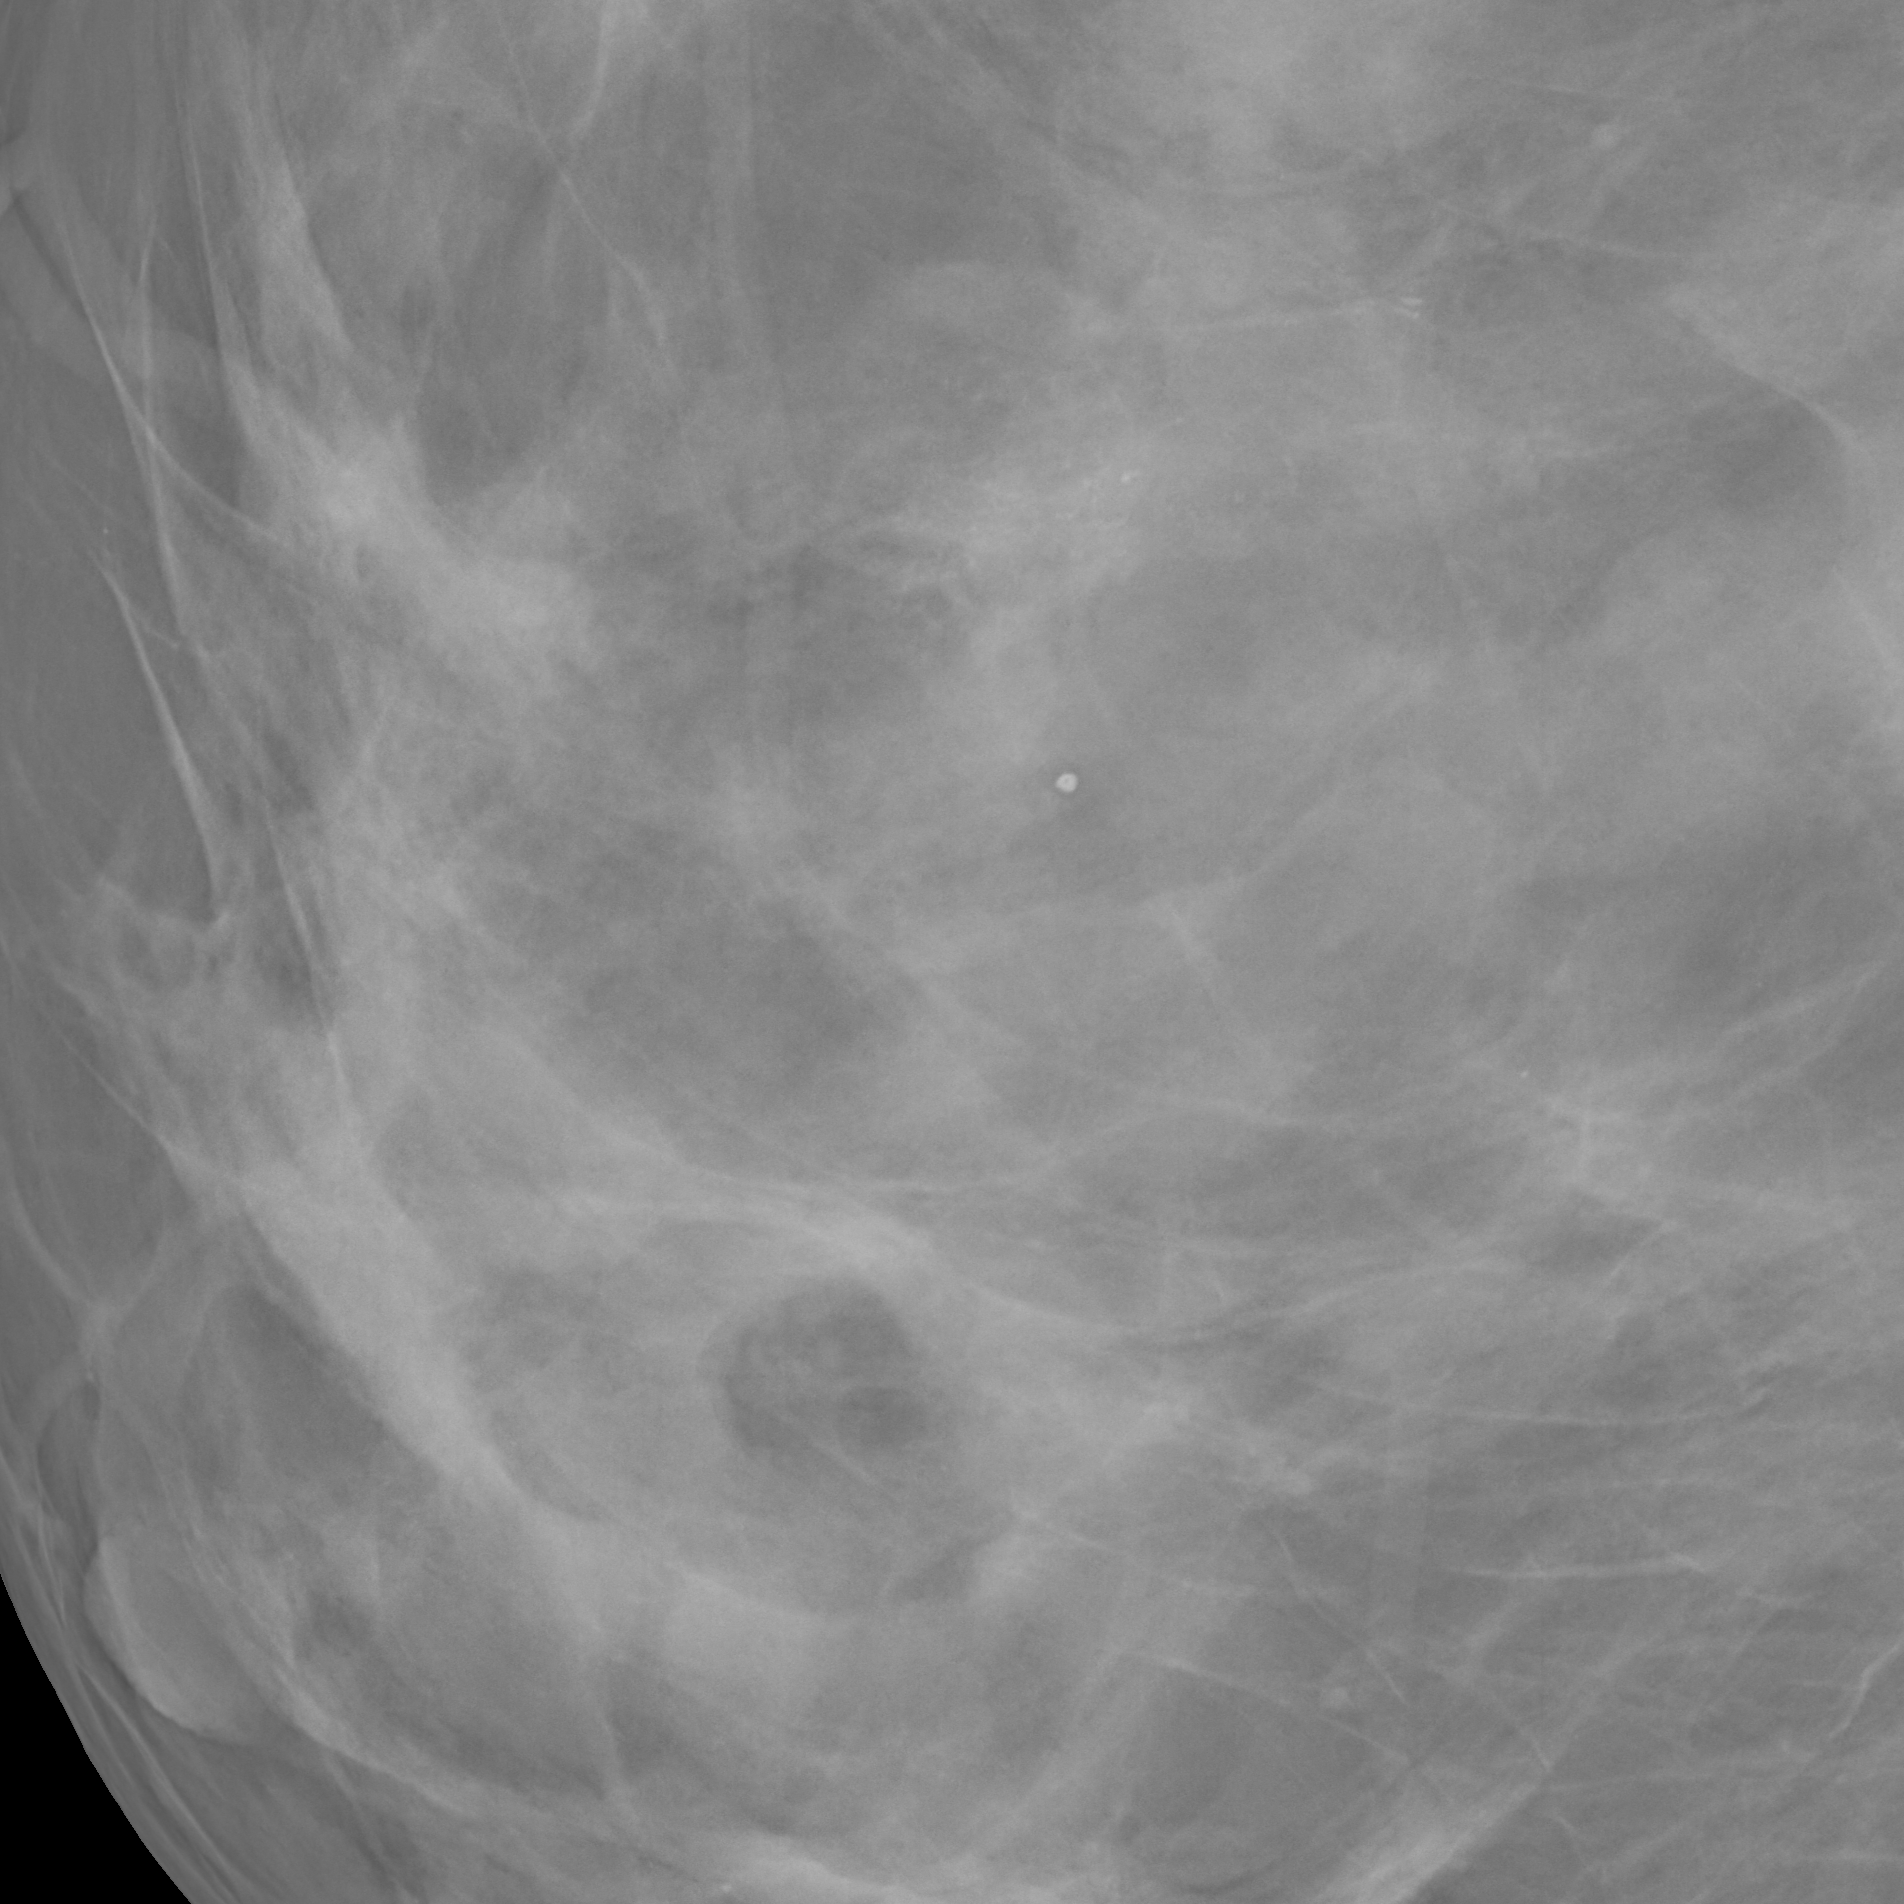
Close-up crop from a mammogram.
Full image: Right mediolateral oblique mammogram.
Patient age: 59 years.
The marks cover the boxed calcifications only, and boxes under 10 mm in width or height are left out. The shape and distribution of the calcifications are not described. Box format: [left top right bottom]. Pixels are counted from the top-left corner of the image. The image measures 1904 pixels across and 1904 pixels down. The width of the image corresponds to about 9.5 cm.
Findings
Marked: microcalcifications, at [844 349 1616 611].
The box measures about 39 x 13 mm (width x height).